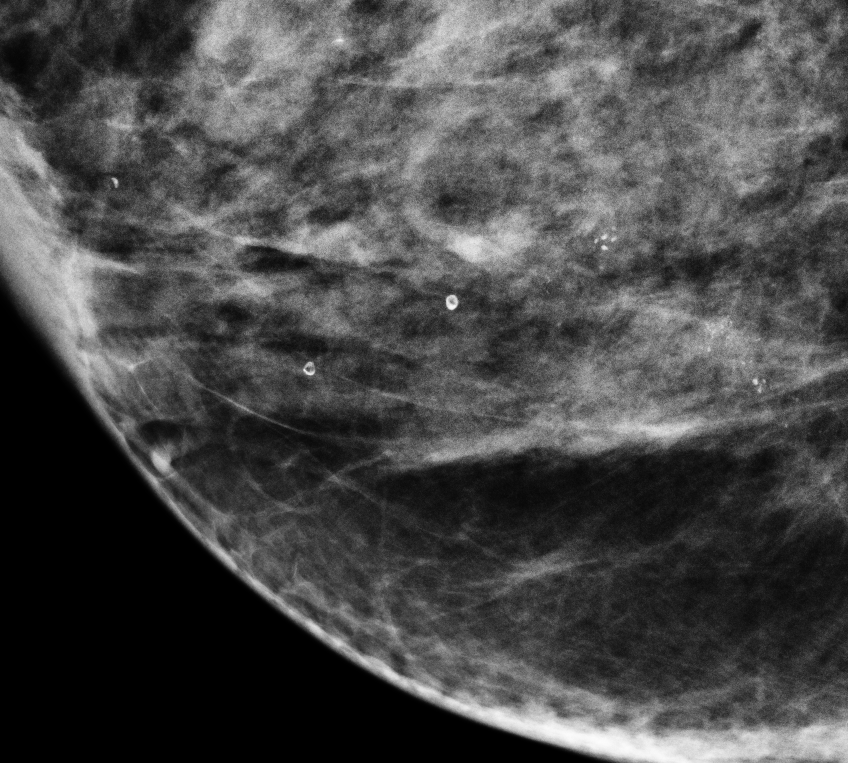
Part of a mammogram, cropped from the full view.
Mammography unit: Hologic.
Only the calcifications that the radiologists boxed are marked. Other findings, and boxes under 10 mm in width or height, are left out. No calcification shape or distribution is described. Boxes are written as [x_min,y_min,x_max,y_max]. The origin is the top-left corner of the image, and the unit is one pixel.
In the image, one box marks calcifications, at [573,213,817,409].